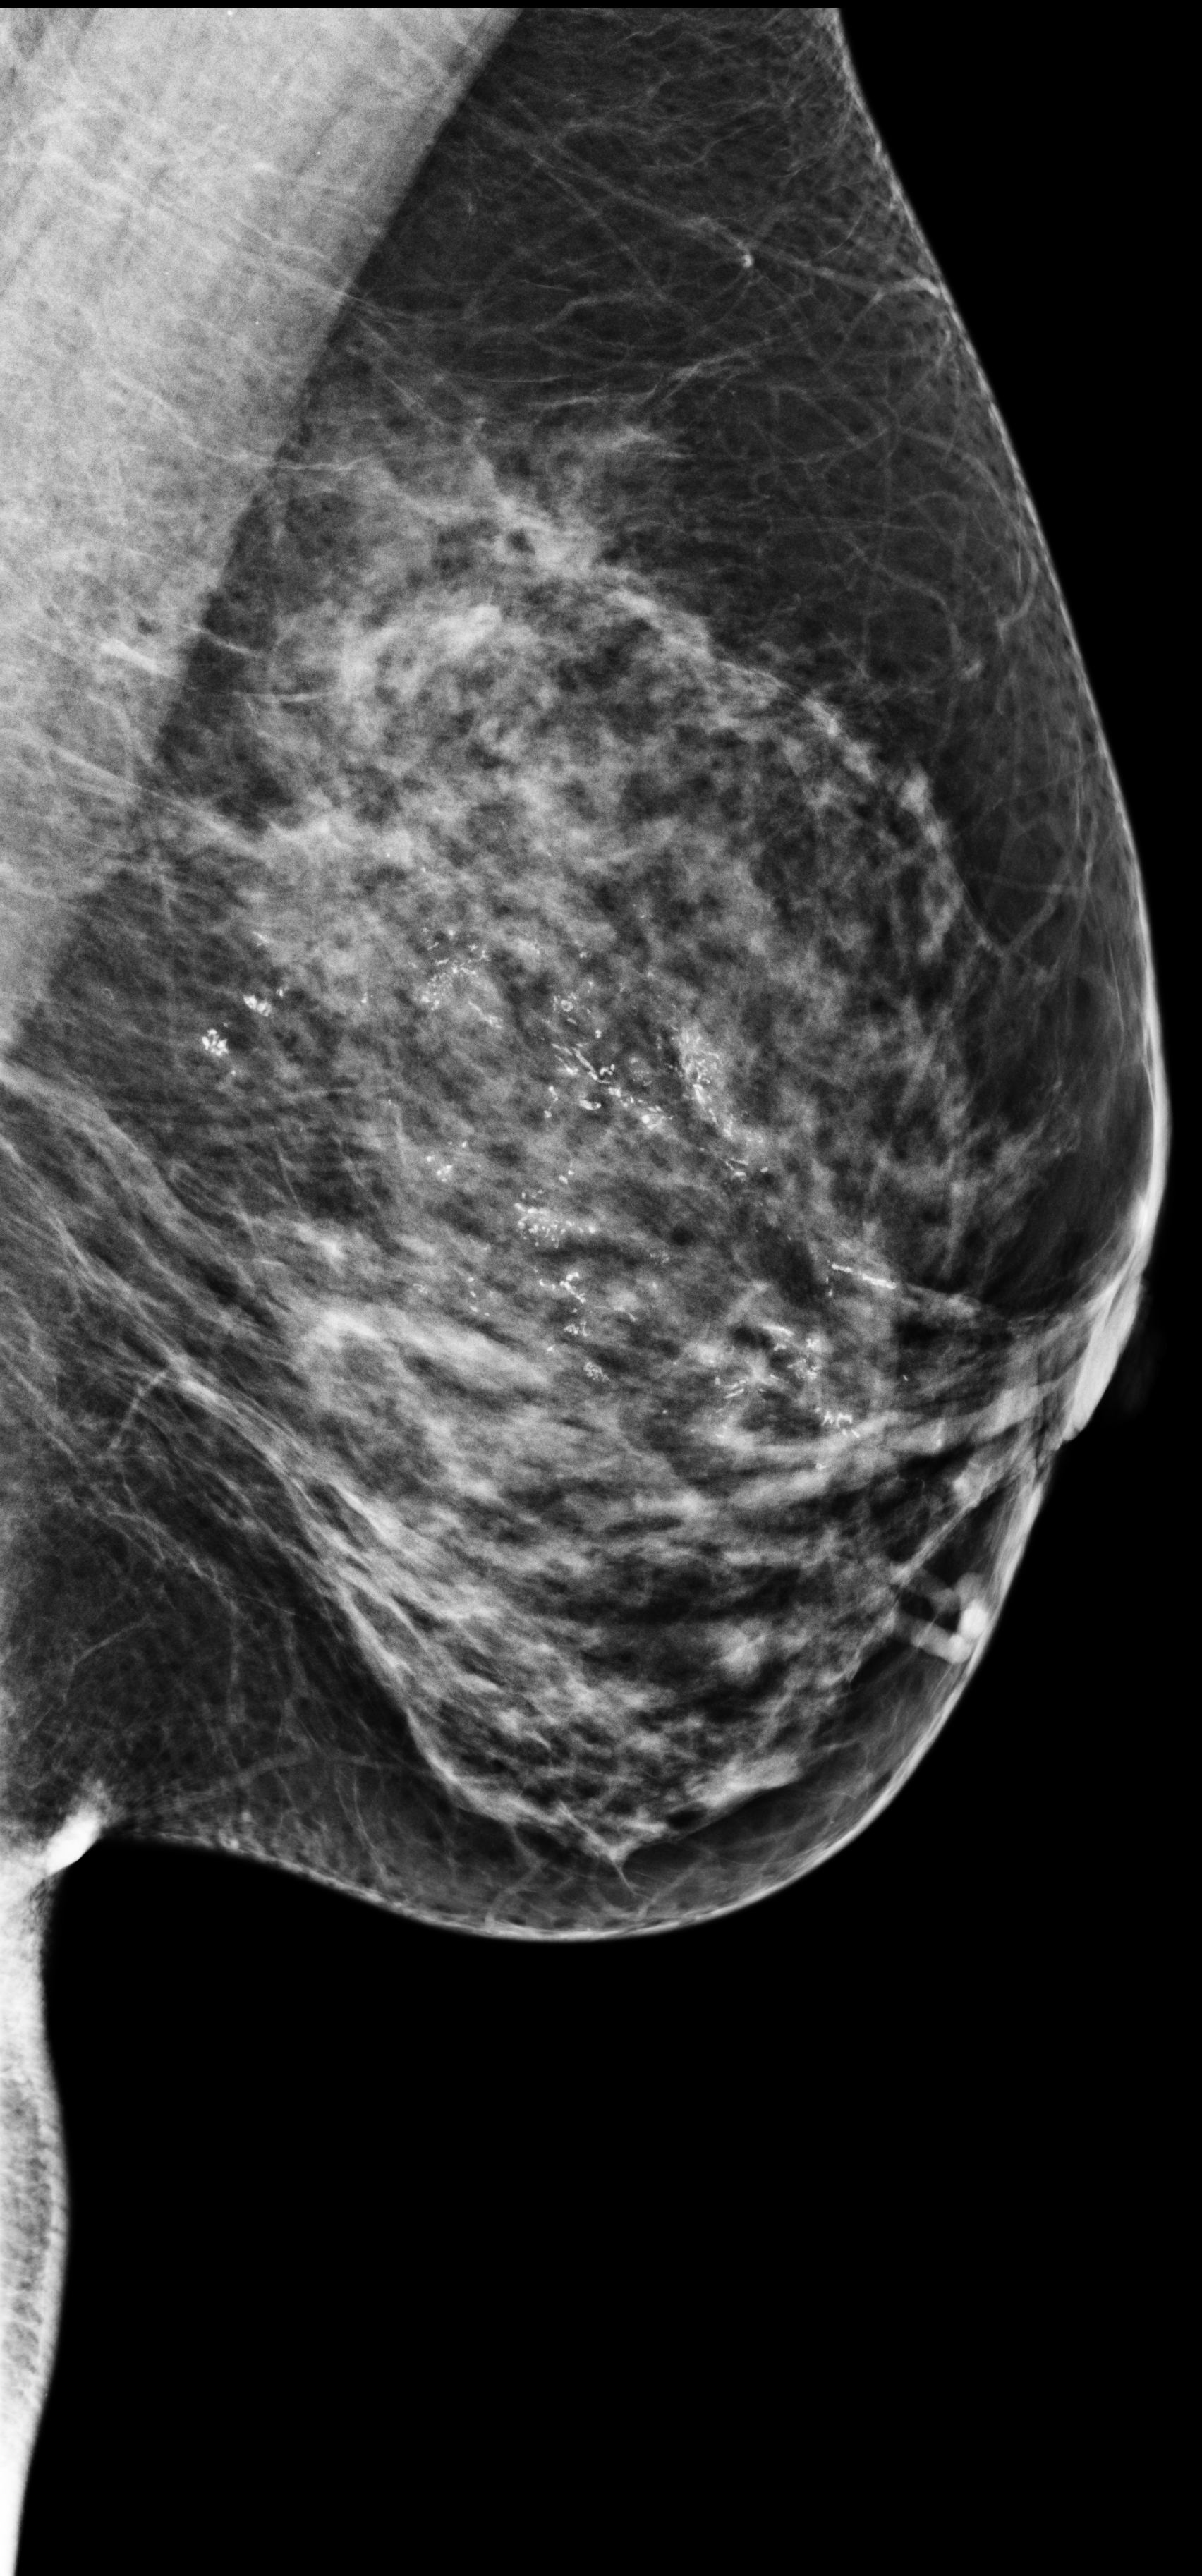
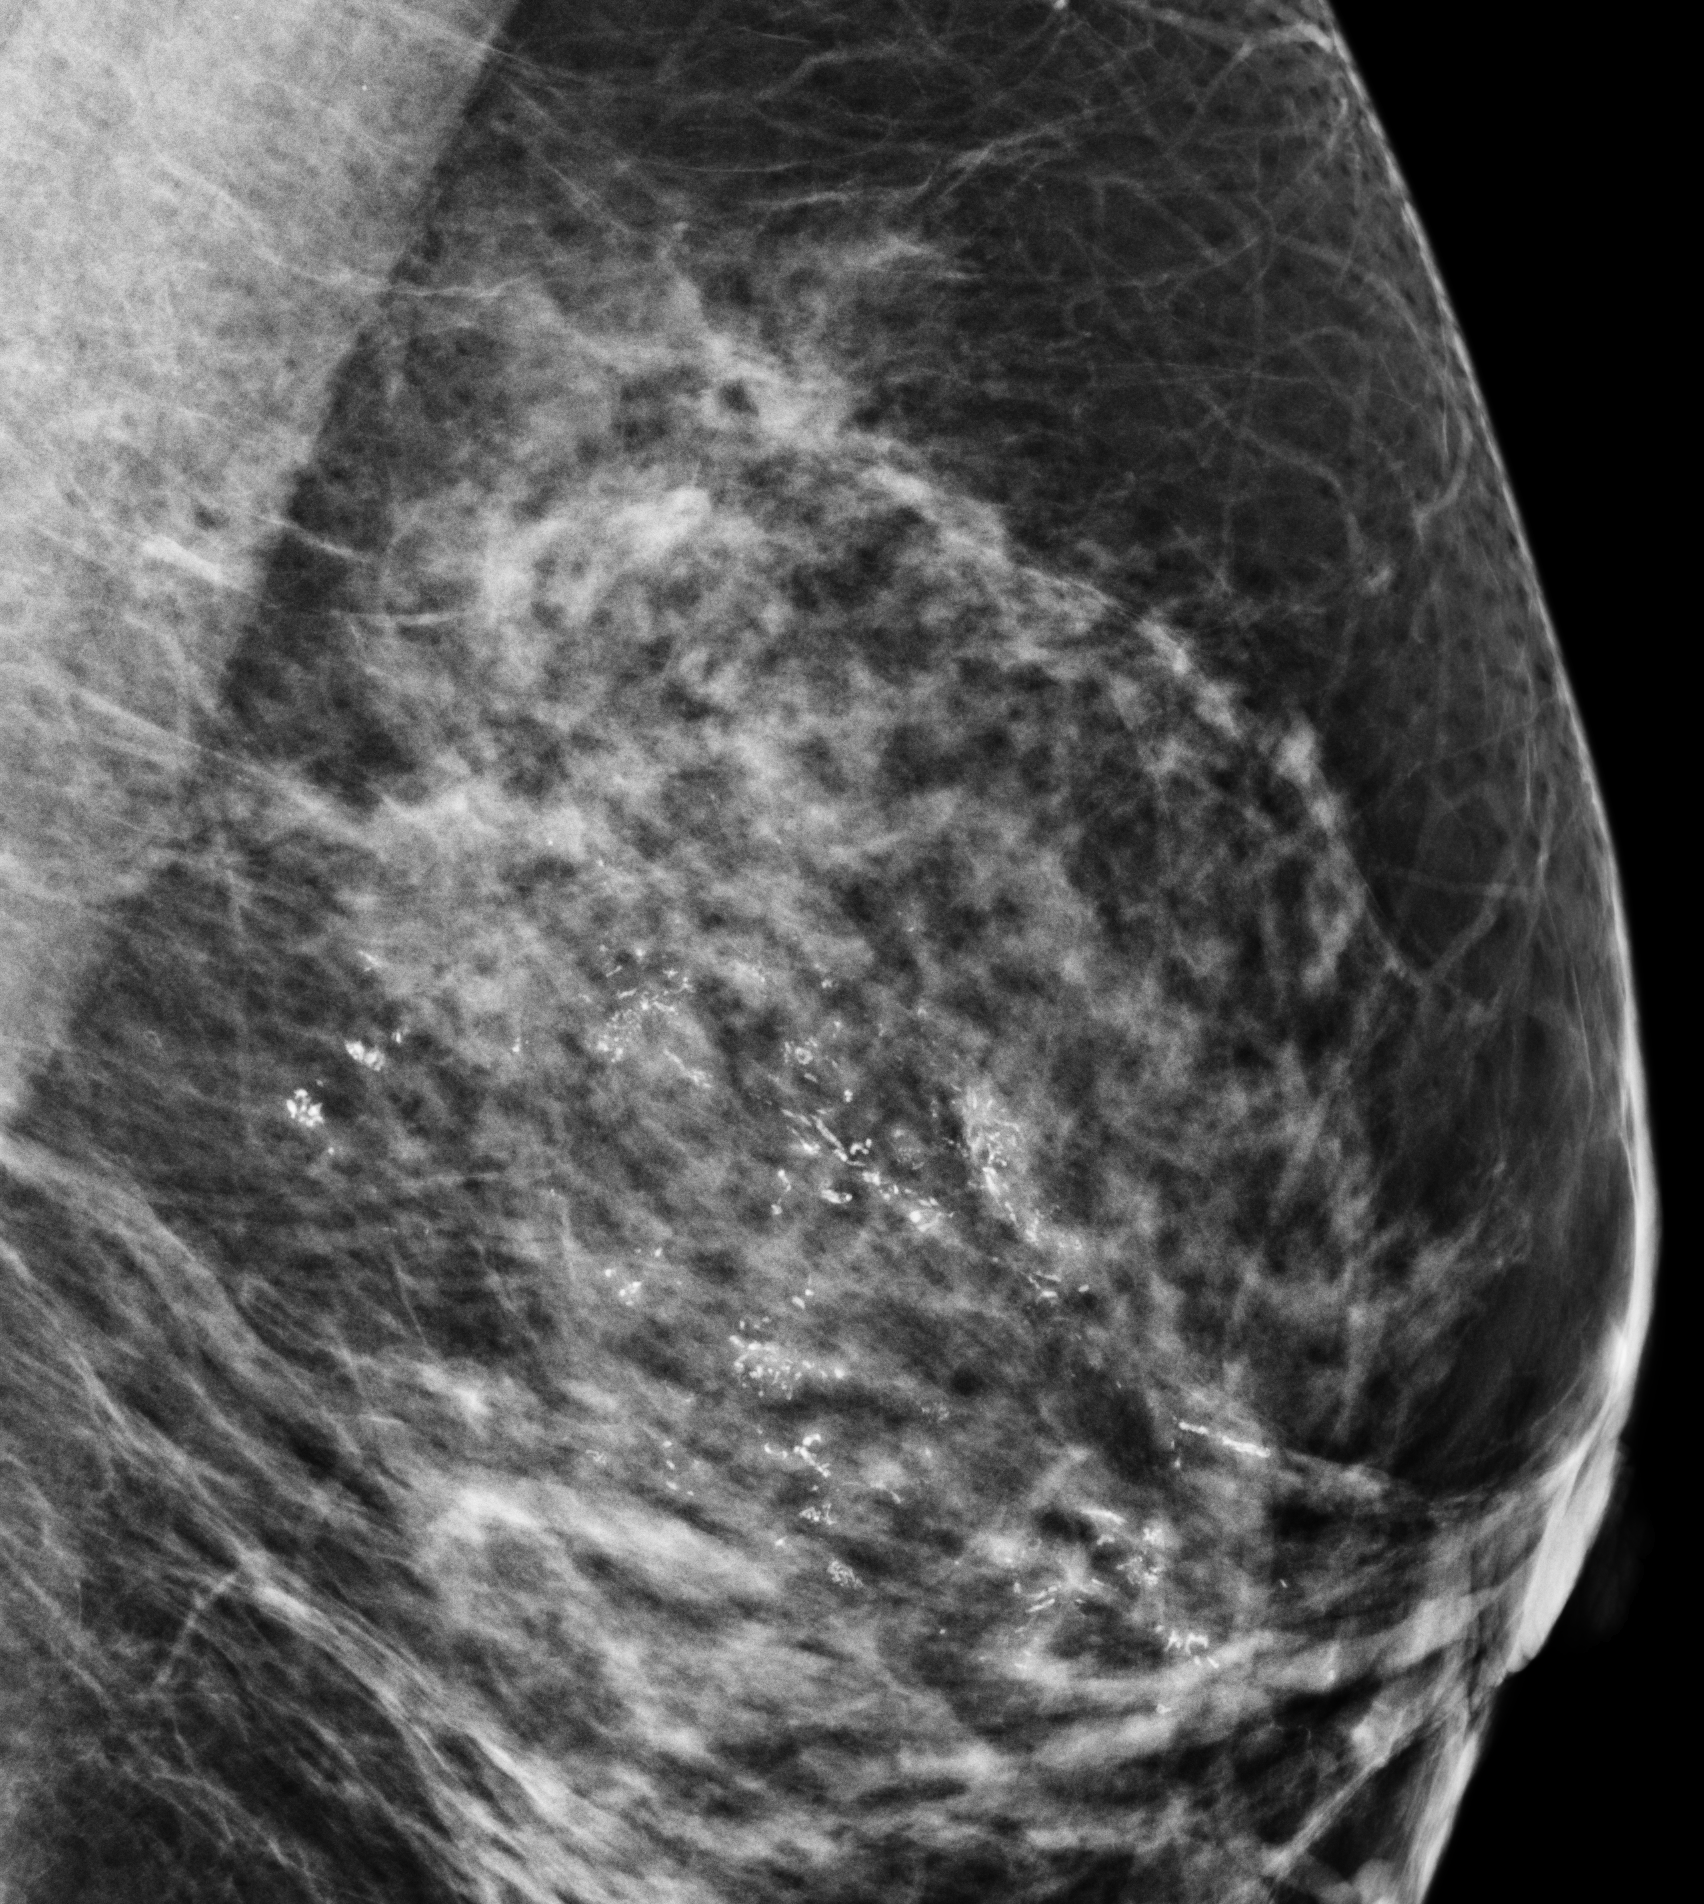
Mediolateral oblique view, left breast, digital mammogram.
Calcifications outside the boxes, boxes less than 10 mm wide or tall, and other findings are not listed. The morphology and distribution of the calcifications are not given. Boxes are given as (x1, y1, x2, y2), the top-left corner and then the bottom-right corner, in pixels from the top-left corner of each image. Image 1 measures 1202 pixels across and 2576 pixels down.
Marked microcalcifications in image 1: (189, 851, 995, 1477)
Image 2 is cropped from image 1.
Marked microcalcifications in image 2: (268, 836, 1411, 1724)